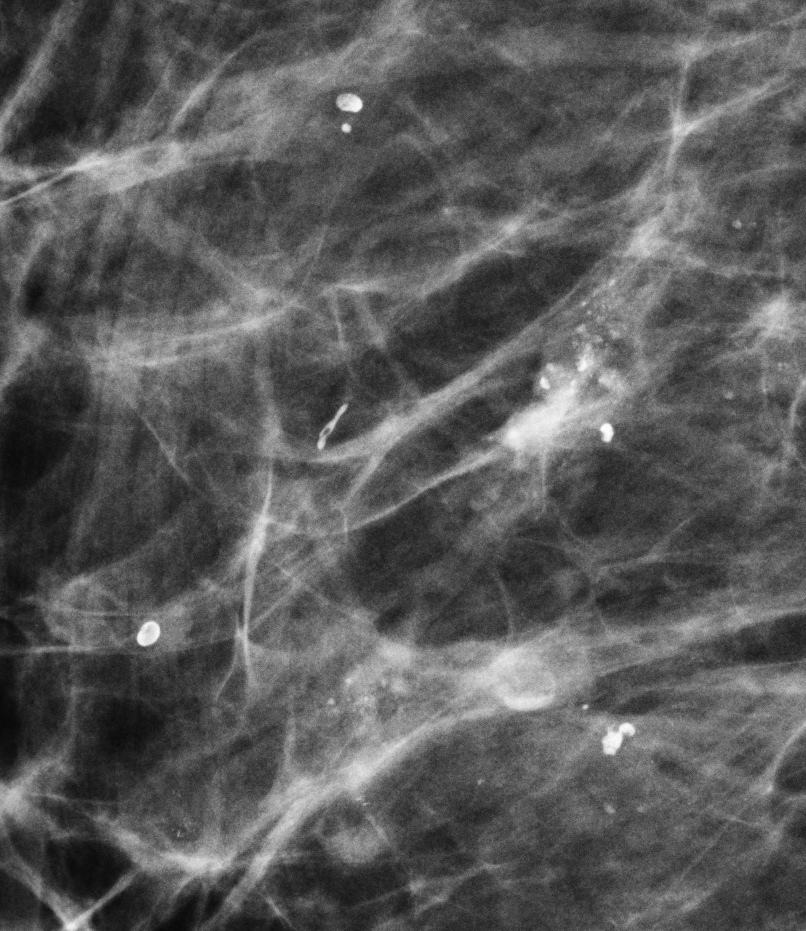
Part of a mammogram, cropped from the full view.
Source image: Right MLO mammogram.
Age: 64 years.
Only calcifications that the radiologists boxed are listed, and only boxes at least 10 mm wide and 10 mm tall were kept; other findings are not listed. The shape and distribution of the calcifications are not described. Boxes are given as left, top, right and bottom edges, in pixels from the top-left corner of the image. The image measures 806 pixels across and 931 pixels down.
Marked: calcifications, at {"left": 281, "top": 610, "right": 472, "bottom": 858}.